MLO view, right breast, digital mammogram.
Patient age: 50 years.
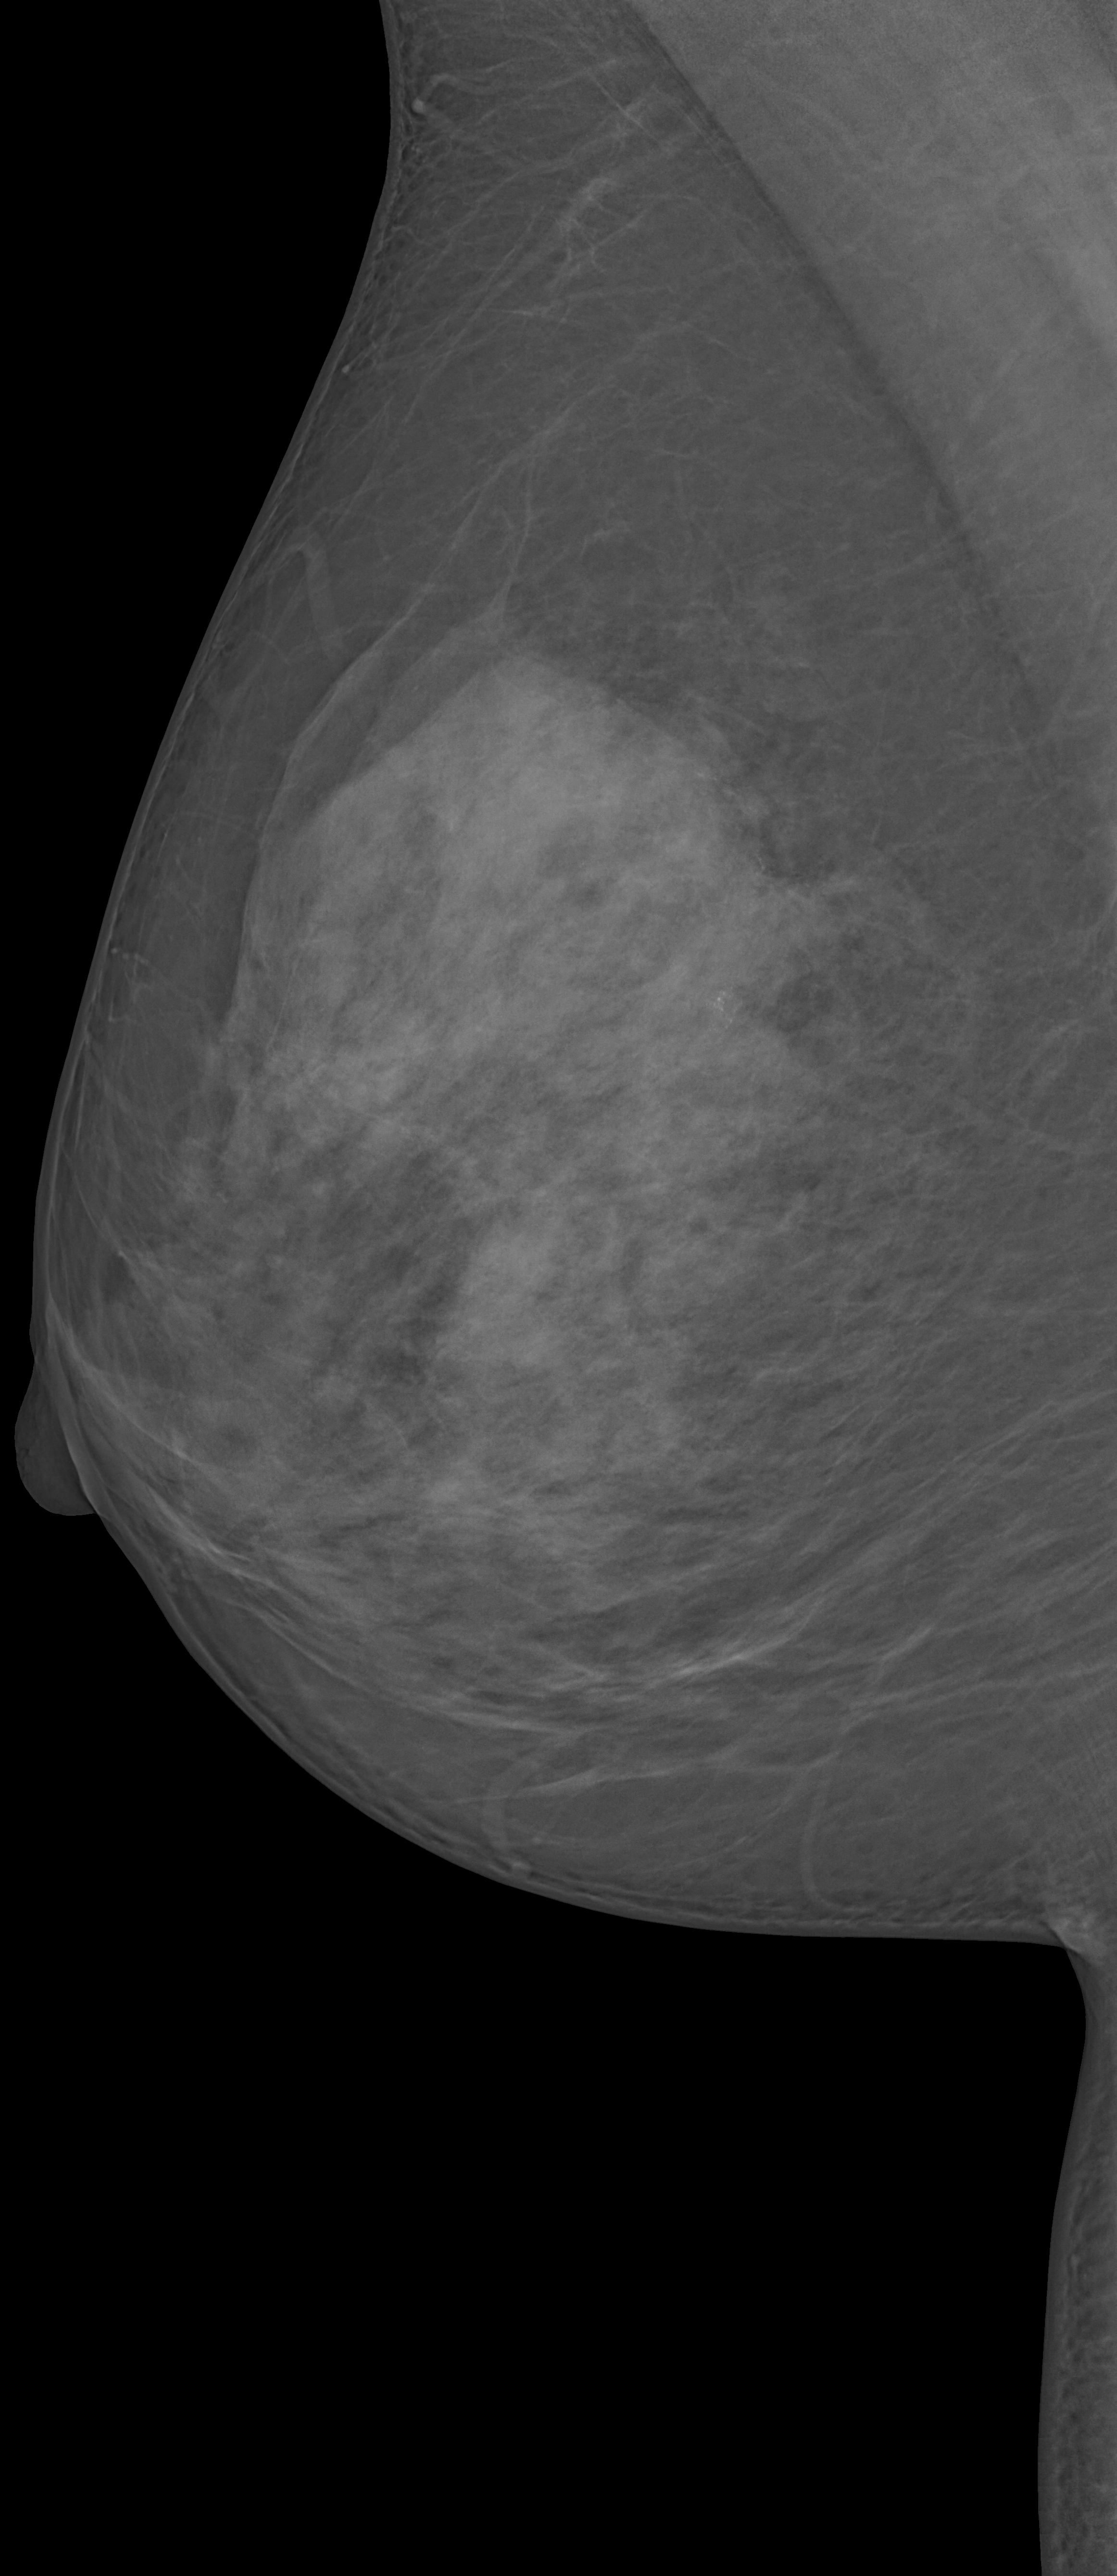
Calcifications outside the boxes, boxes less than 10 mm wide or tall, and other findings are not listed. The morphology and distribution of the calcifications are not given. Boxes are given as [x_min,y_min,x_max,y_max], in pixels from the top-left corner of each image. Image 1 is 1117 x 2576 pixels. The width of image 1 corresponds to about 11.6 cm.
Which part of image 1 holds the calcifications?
Microcalcifications are marked in image 1 (one box): [672,761,803,1037].
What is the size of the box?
Size of the box: about 14 x 29 mm (width x height).
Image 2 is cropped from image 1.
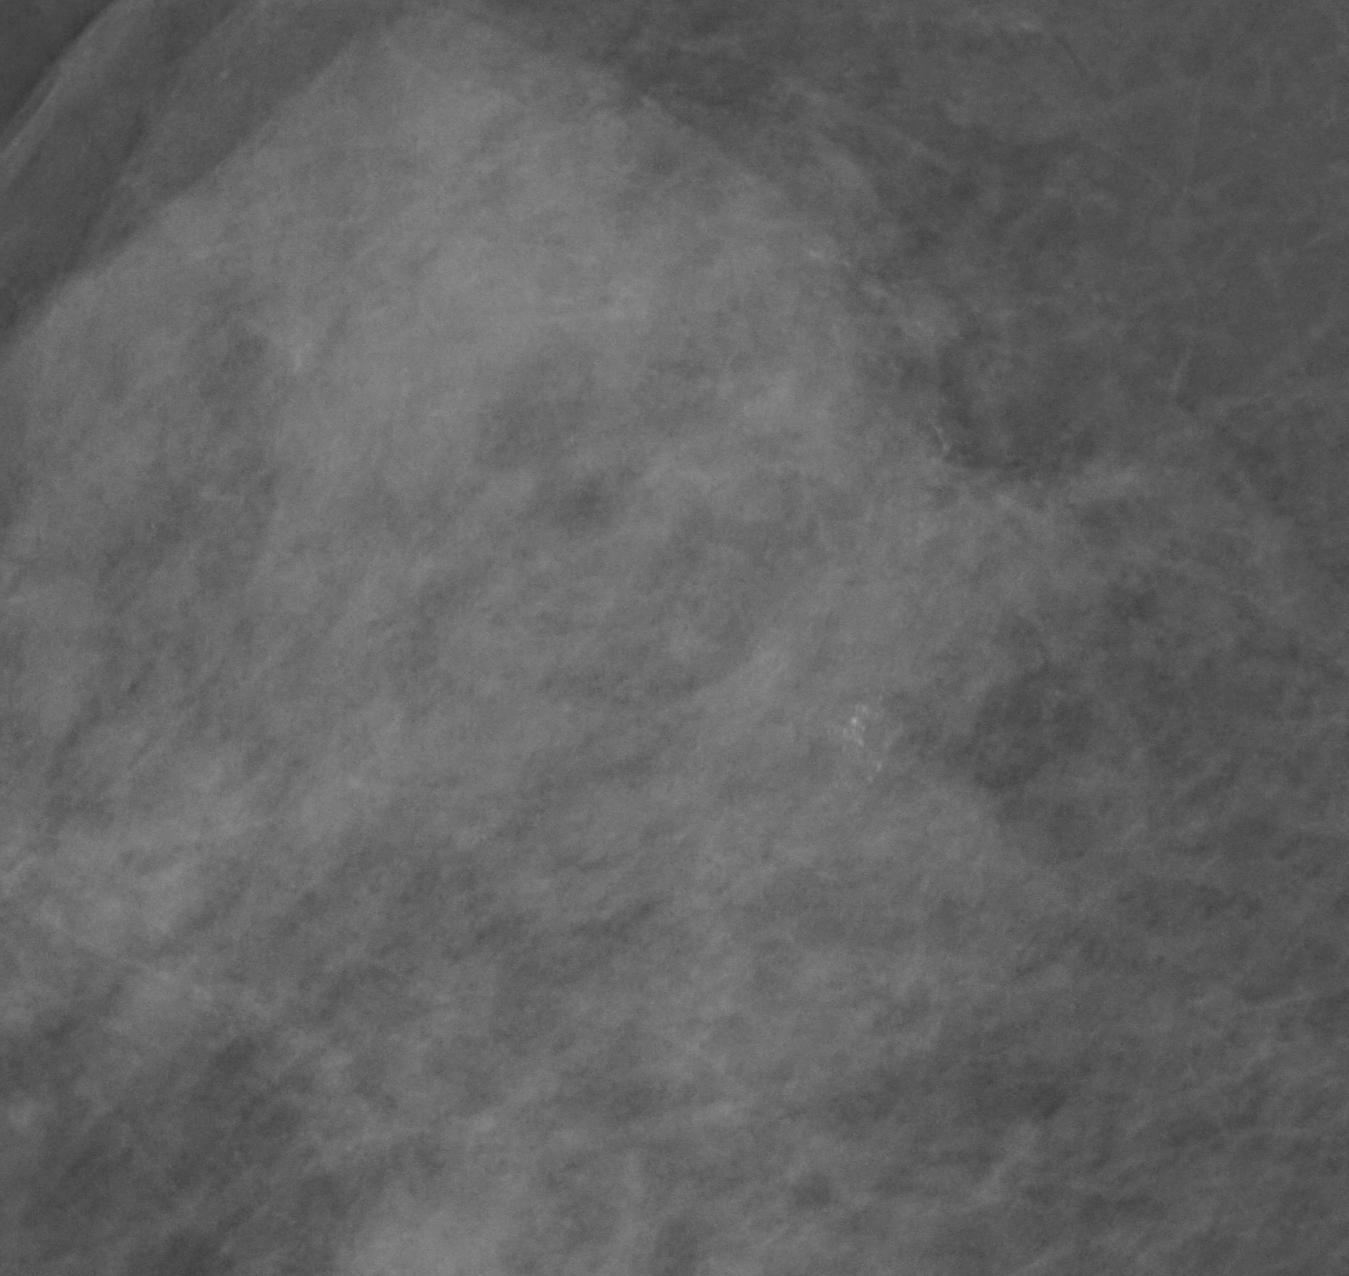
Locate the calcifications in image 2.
Microcalcifications are marked in image 2 (one box): [756,226,1029,799].